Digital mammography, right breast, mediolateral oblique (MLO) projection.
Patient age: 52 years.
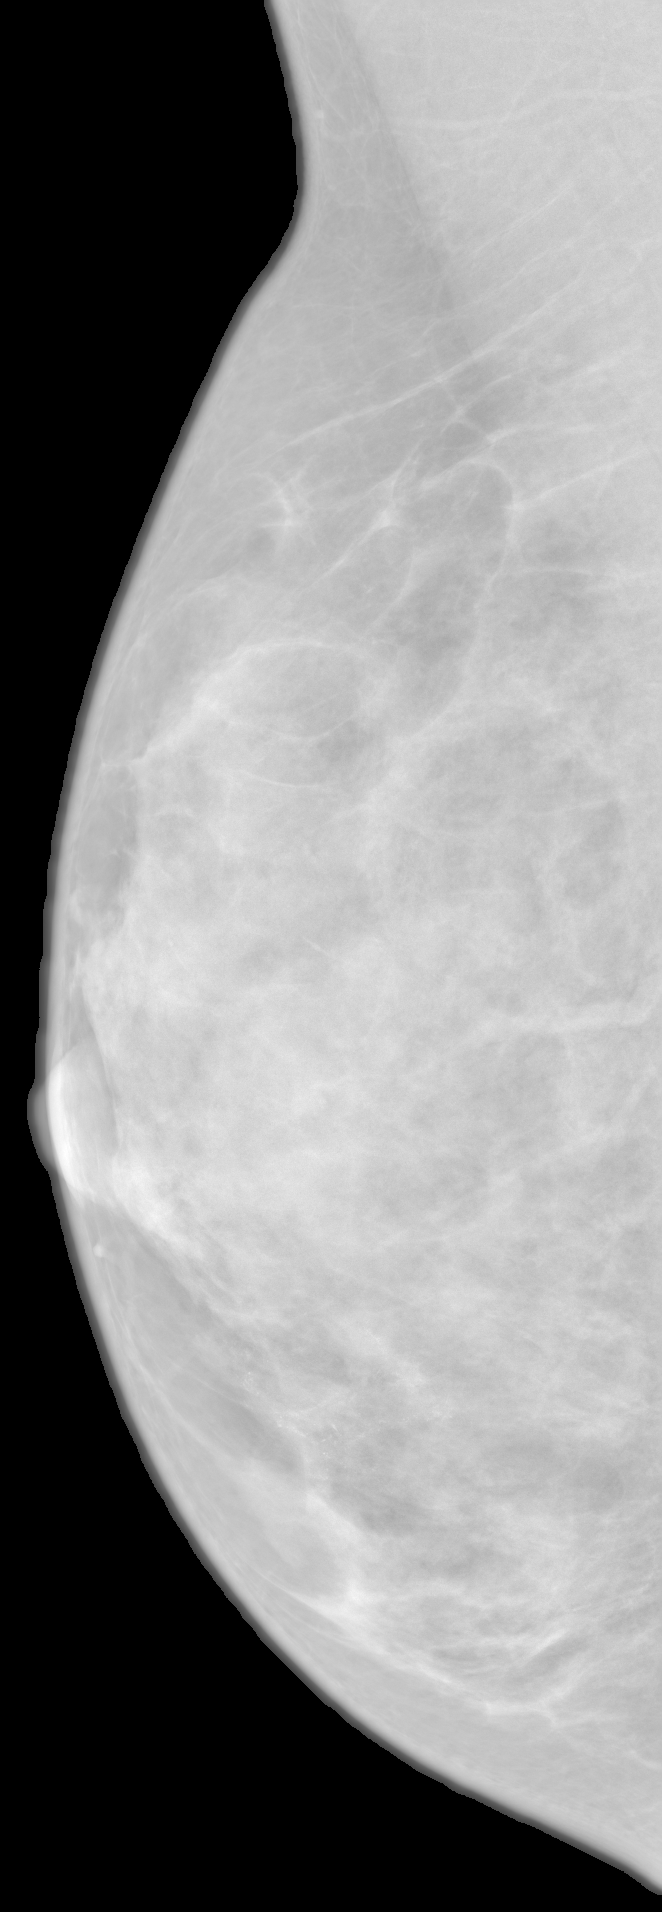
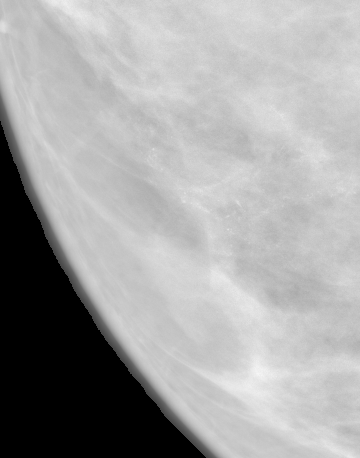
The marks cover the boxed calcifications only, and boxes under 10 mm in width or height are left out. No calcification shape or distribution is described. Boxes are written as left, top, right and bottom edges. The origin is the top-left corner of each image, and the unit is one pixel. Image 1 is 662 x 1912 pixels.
{"image": 1, "finding": "microcalcifications", "boxes": [{"left": 228, "top": 1354, "right": 377, "bottom": 1472}]}
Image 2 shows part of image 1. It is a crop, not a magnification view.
{"image": 2, "finding": "microcalcifications", "boxes": [{"left": 132, "top": 130, "right": 281, "bottom": 248}]}